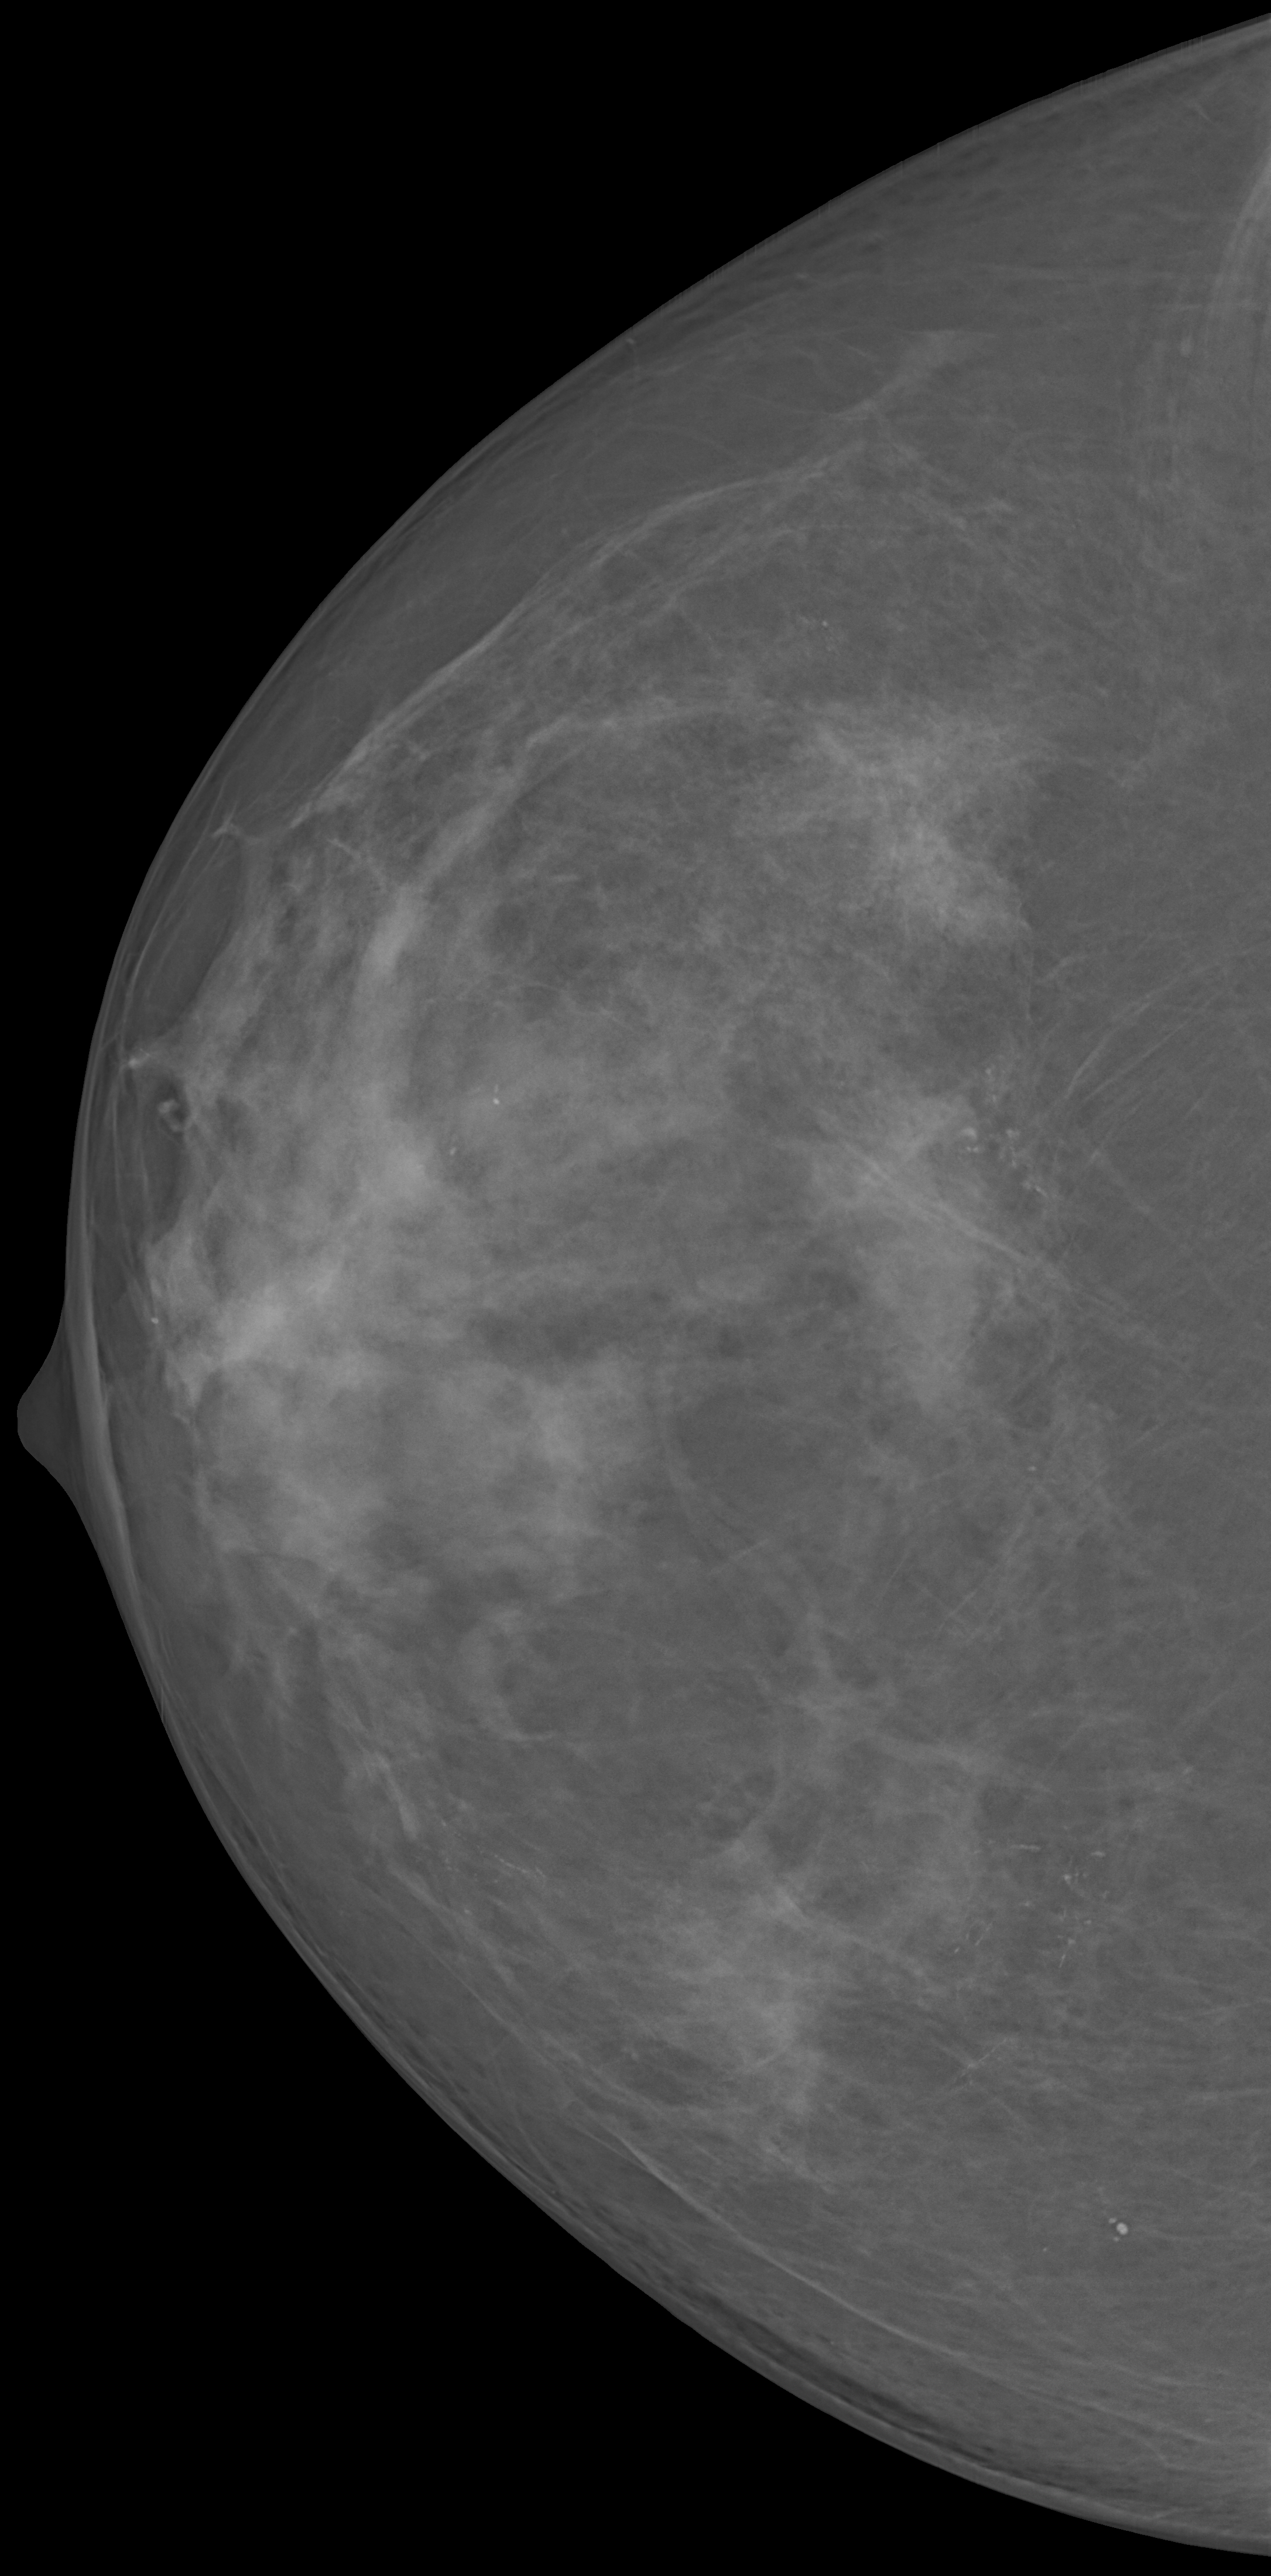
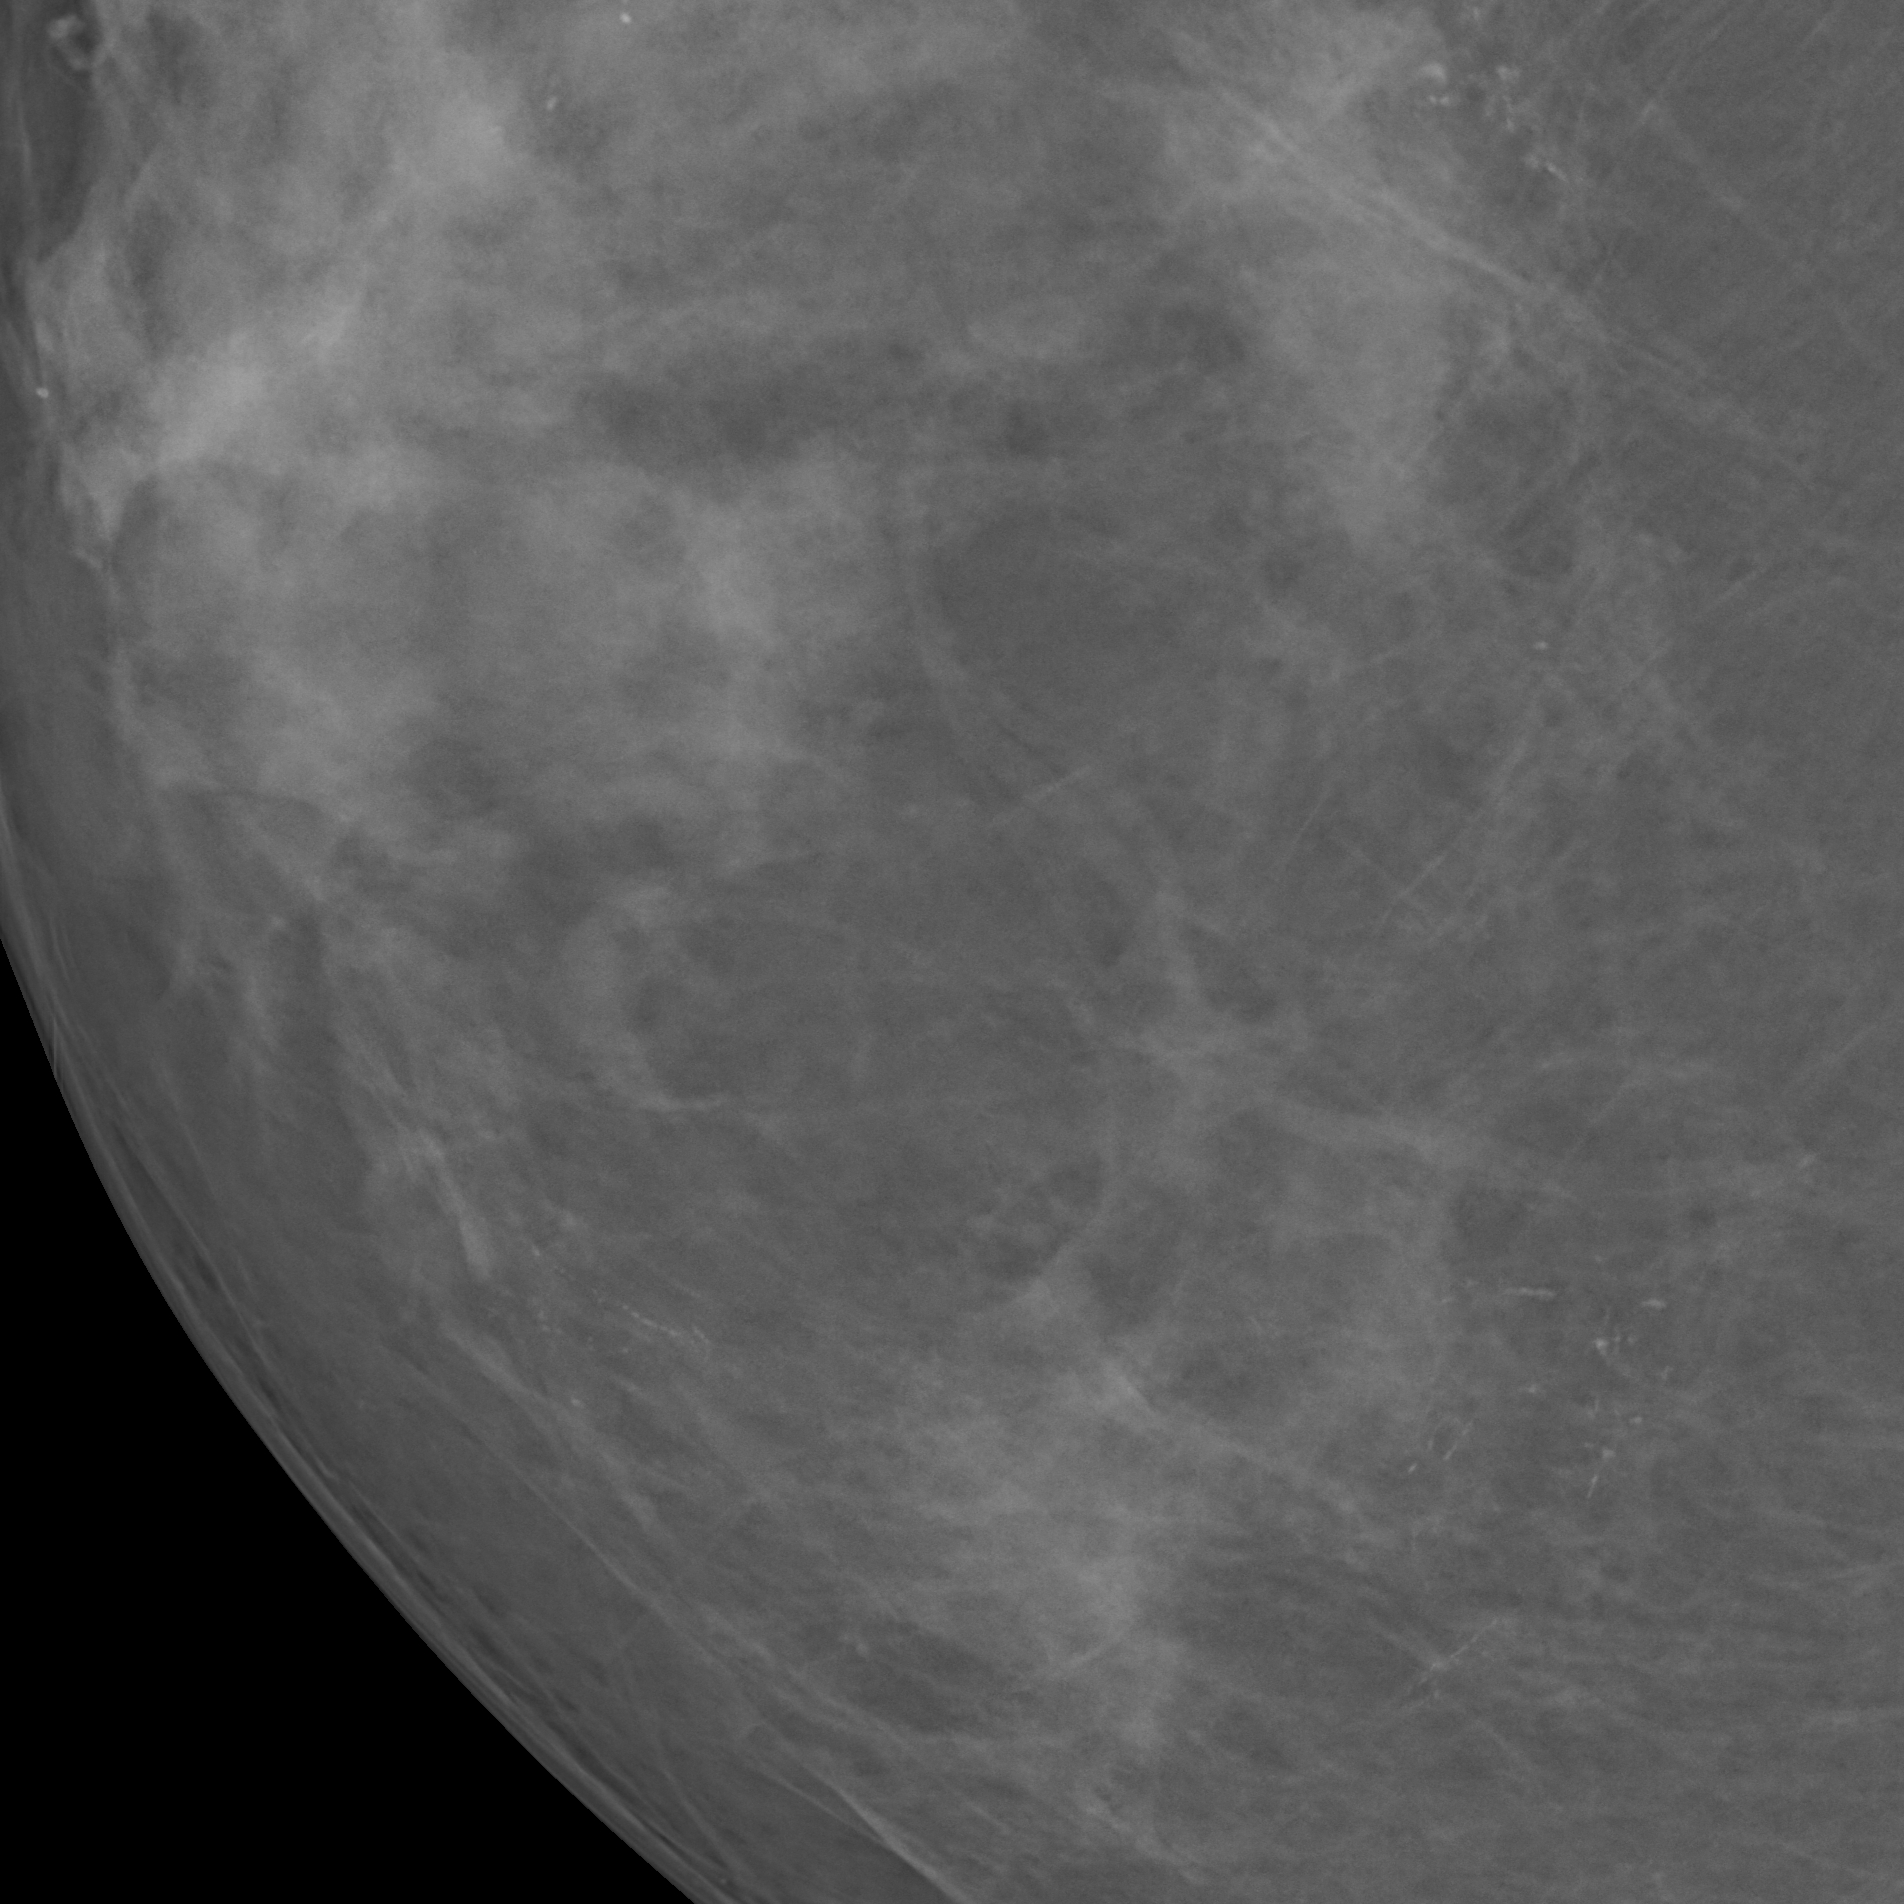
Digital mammography, right breast, CC projection.
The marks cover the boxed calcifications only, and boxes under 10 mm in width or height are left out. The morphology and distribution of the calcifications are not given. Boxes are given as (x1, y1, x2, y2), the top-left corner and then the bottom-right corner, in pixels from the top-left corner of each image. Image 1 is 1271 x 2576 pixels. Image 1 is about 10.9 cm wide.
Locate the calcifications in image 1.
In image 1, one box marks microcalcifications, at (331, 1713, 1204, 2049).
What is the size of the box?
The box measures about 75 x 29 mm (width x height).
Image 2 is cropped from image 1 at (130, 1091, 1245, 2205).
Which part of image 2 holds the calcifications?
In image 2, the box around the marked calcifications lies at (343, 1063, 1834, 1637).